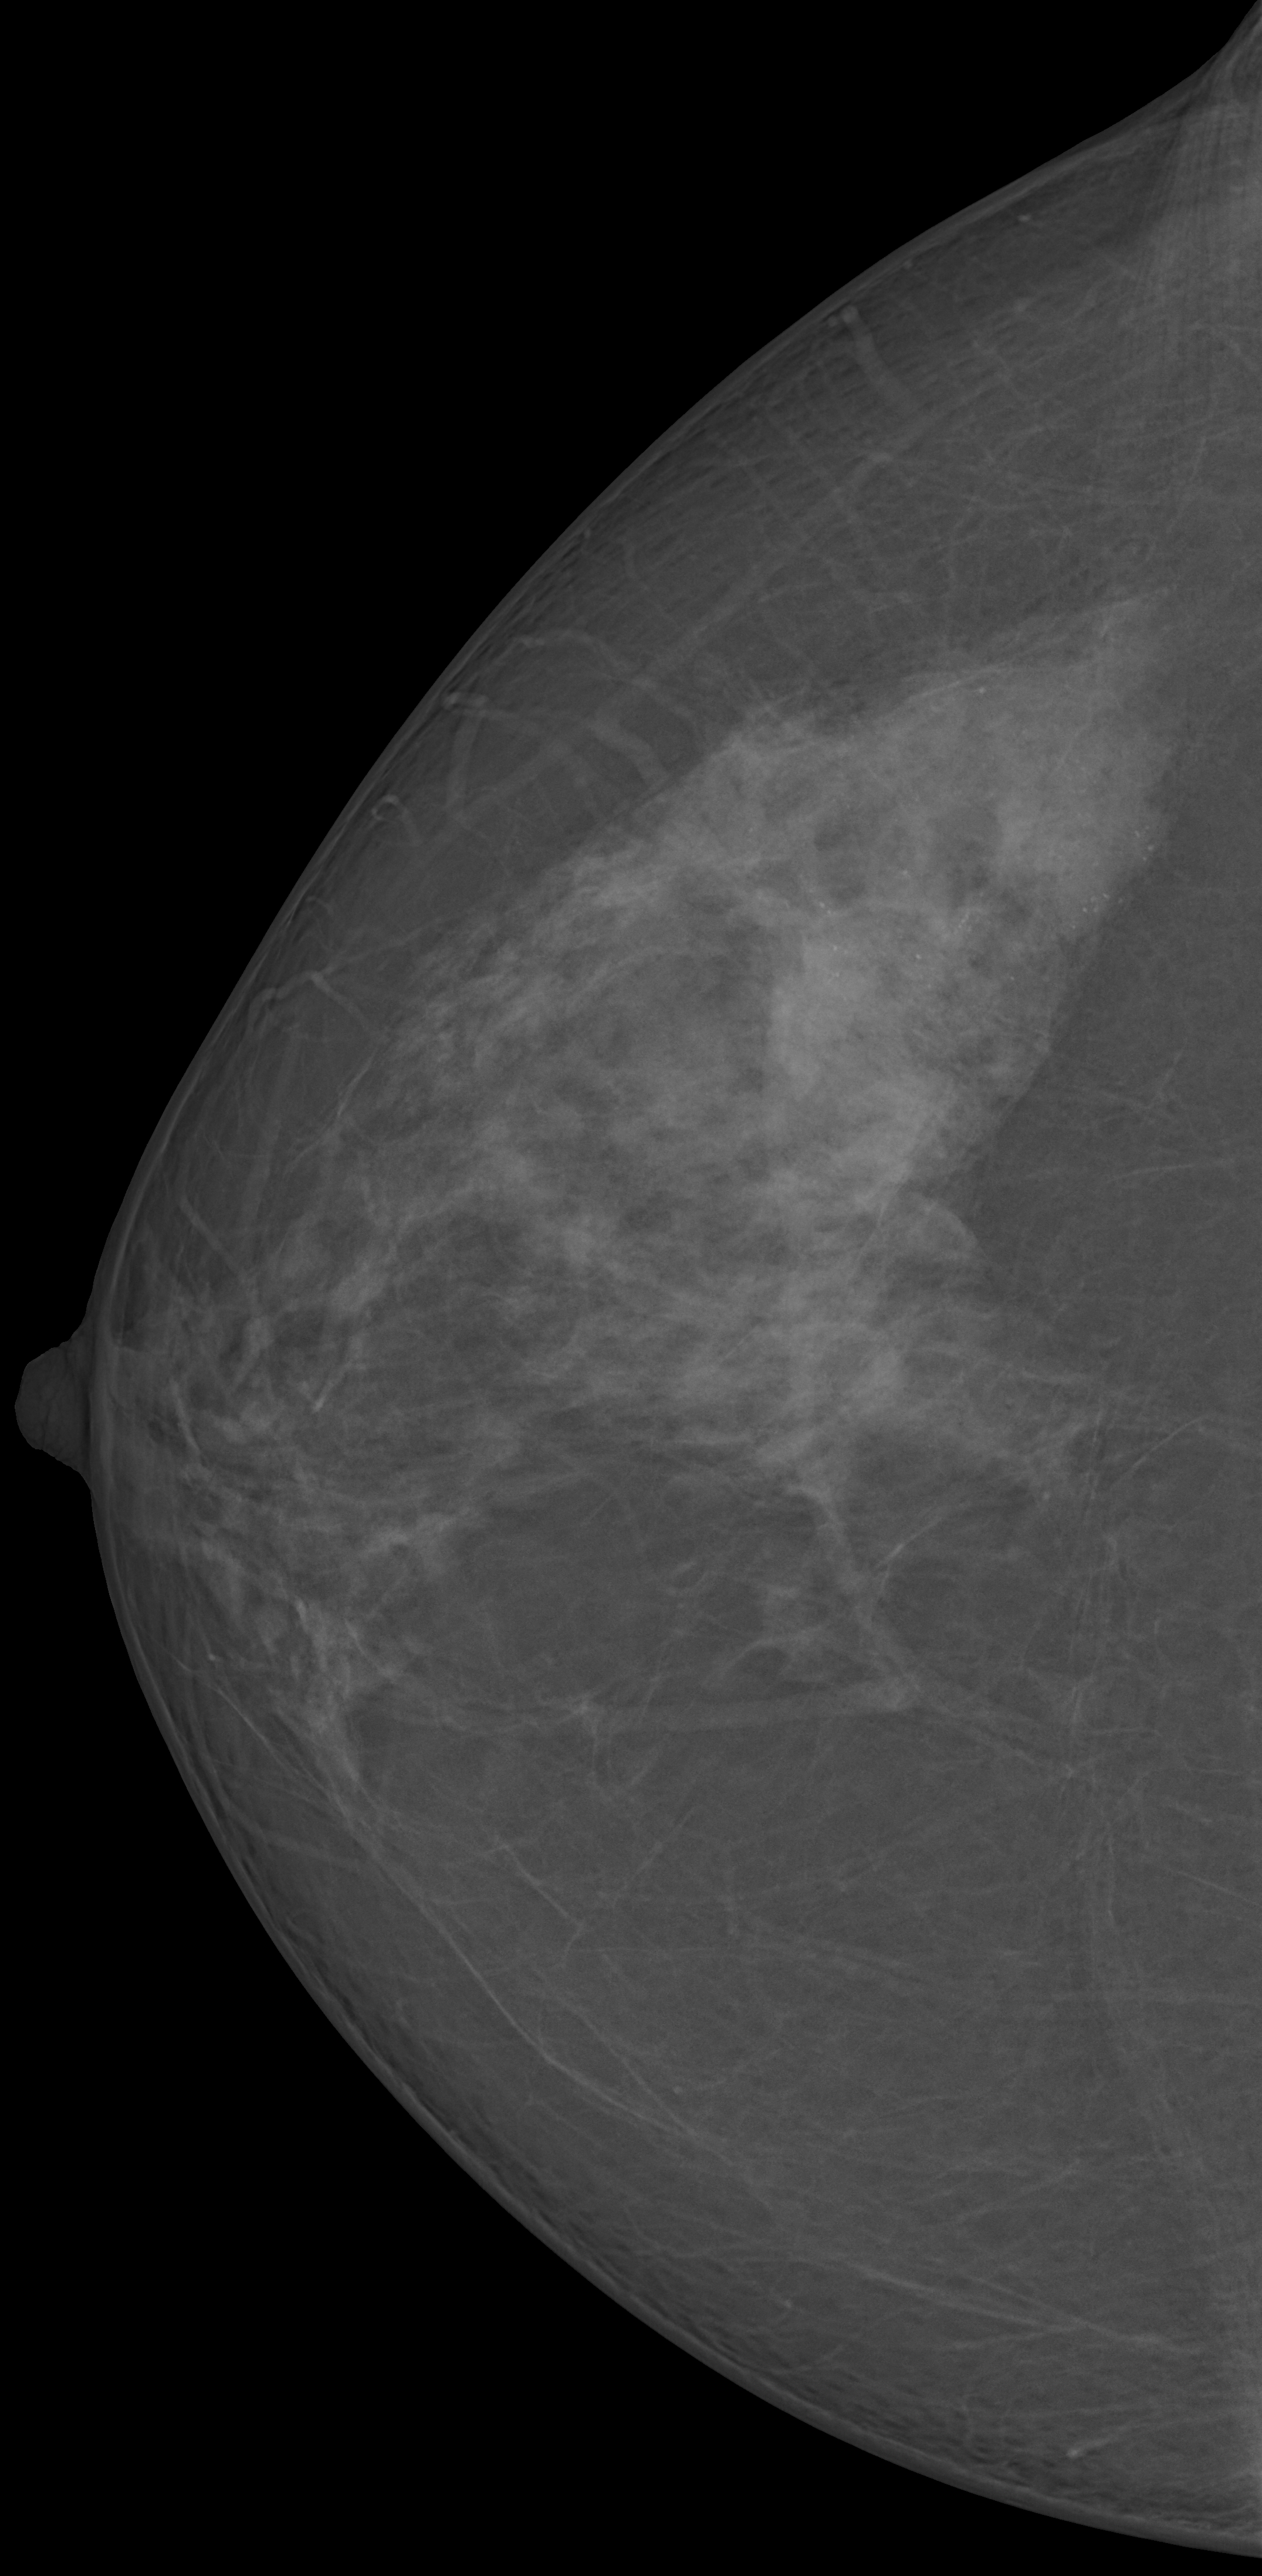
Examination: mammography. Right breast, craniocaudal (CC) view.
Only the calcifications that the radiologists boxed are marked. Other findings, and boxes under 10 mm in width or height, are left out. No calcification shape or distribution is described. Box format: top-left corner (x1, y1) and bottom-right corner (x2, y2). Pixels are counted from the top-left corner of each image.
Marked microcalcifications in image 1: (x1=733, y1=669, x2=1179, y2=1069)
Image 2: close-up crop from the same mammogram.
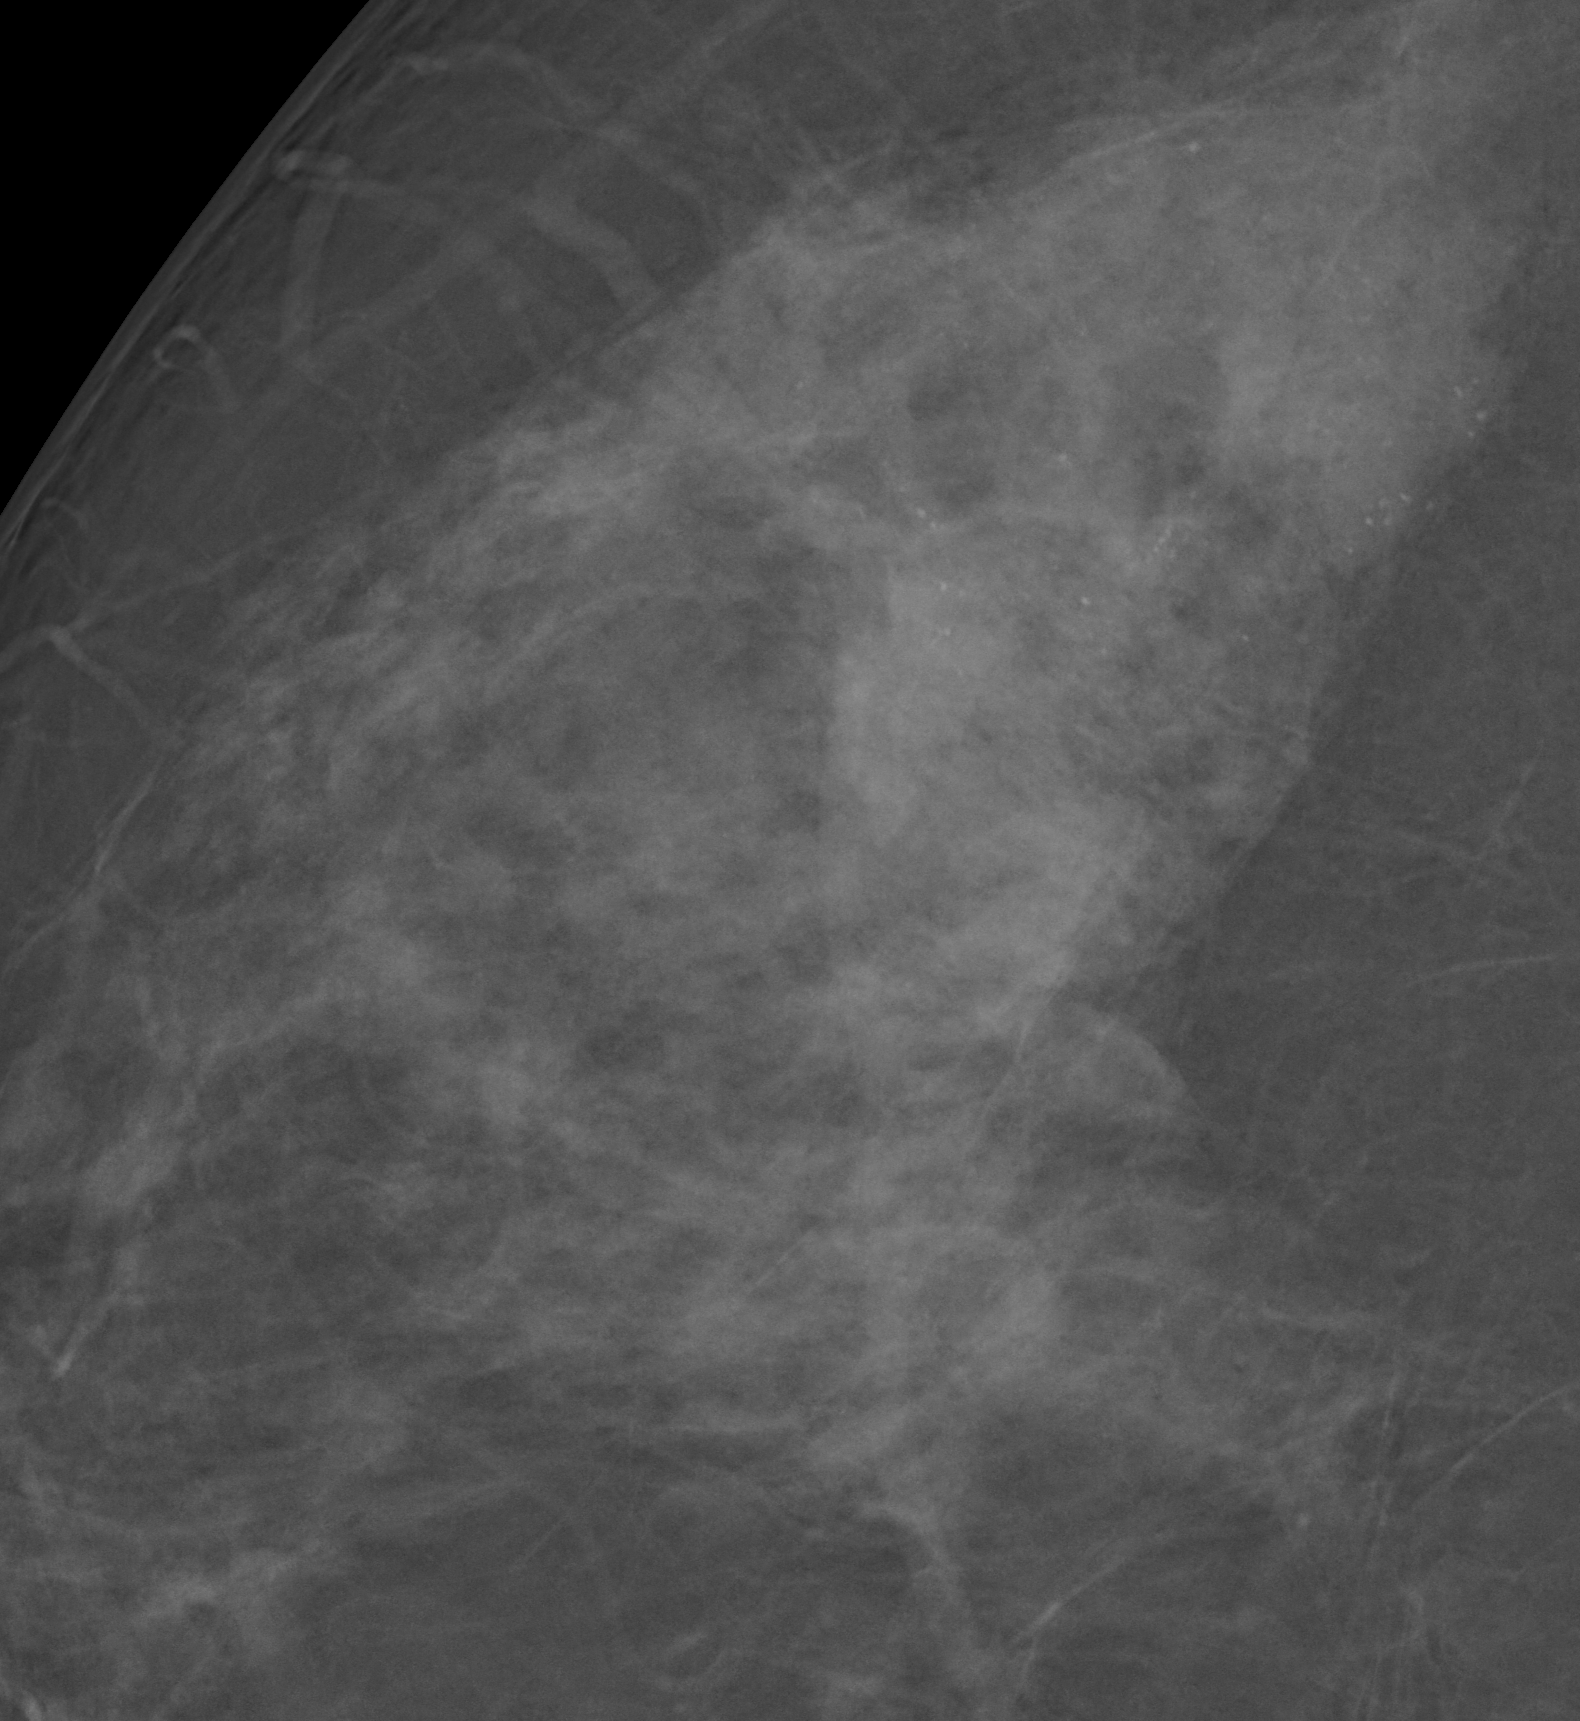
Marked microcalcifications in image 2: (x1=769, y1=111, x2=1529, y2=793)